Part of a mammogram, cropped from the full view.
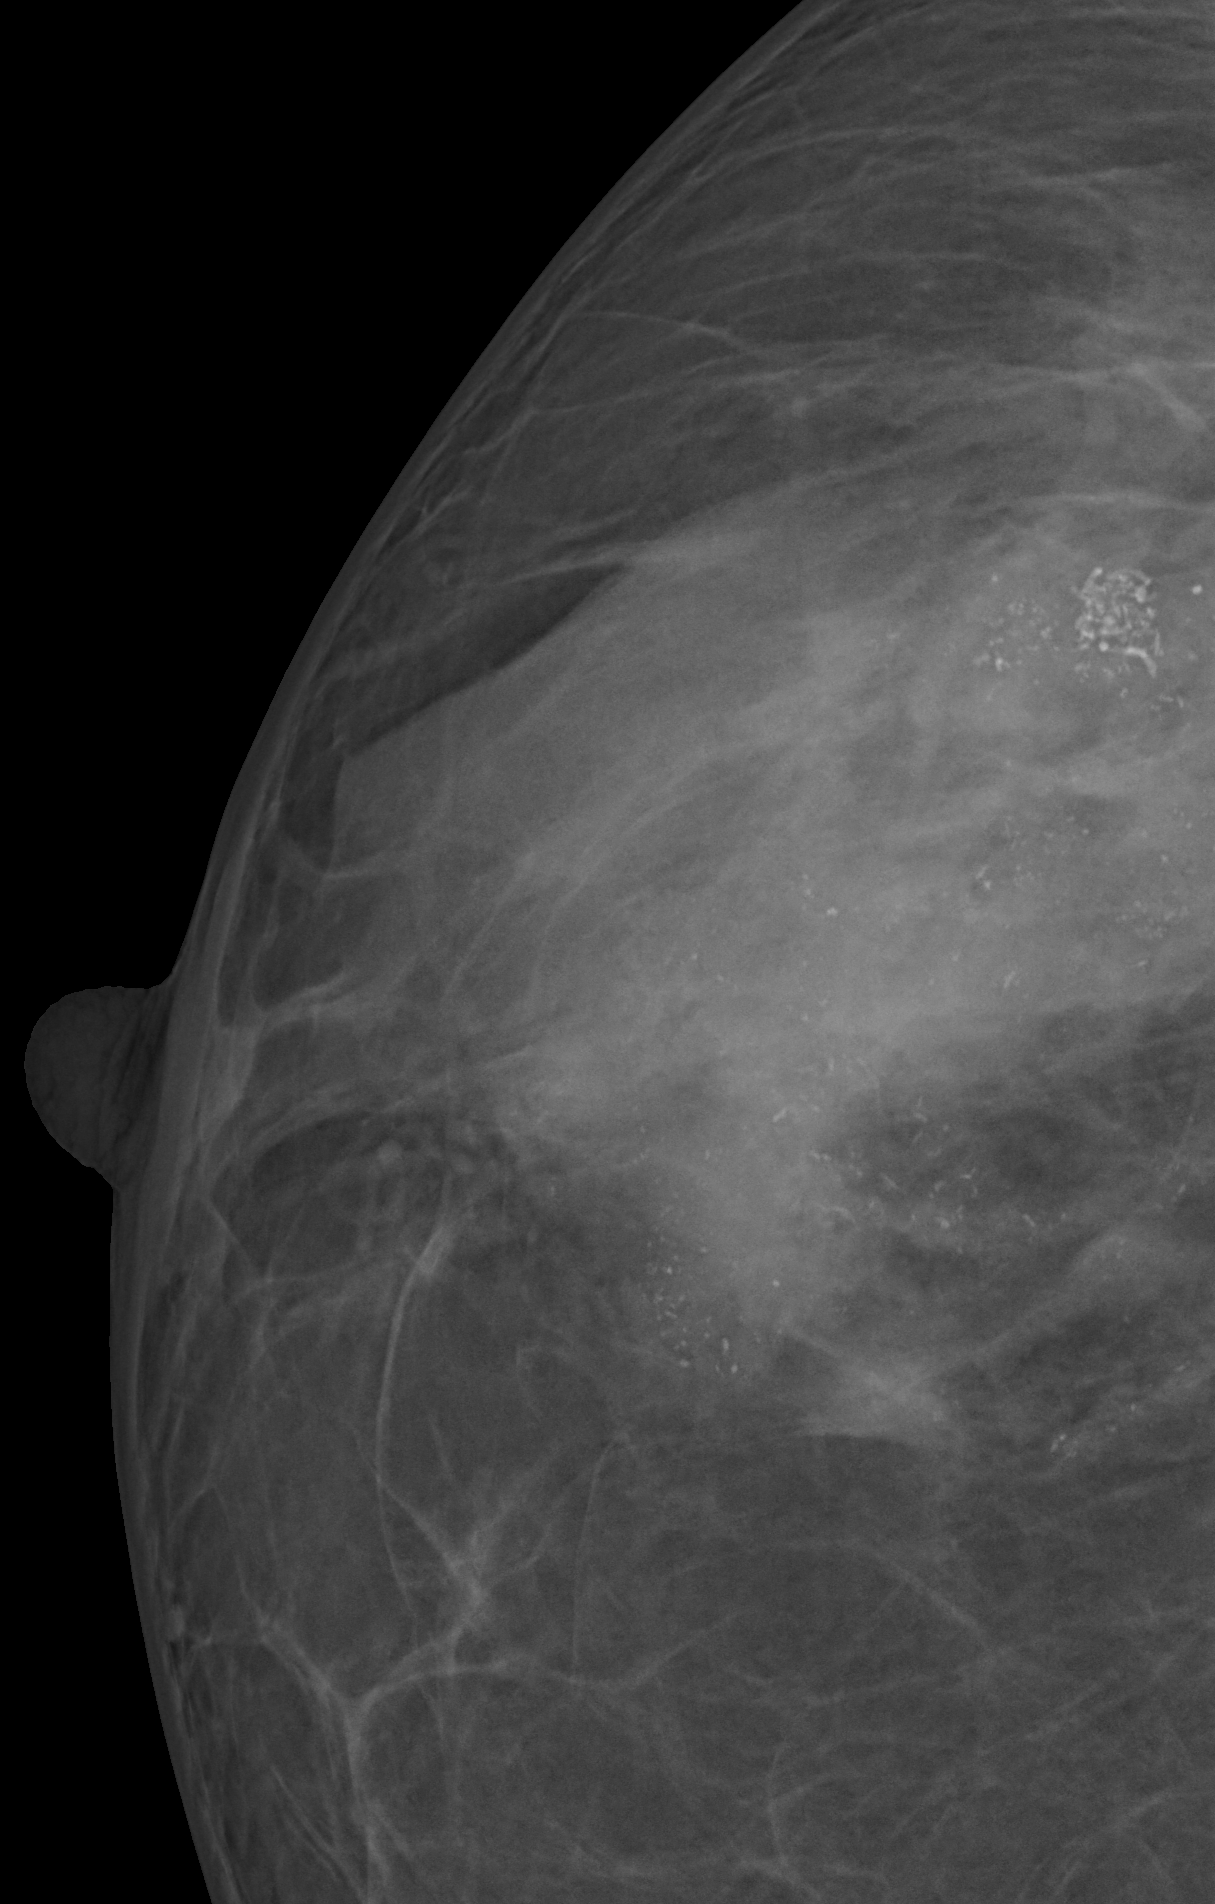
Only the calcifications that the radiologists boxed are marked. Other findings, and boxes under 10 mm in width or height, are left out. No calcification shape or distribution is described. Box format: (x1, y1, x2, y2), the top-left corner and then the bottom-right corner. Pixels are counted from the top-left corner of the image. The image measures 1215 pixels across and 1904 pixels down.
Microcalcifications are marked (one box): (466, 474, 1201, 1502).